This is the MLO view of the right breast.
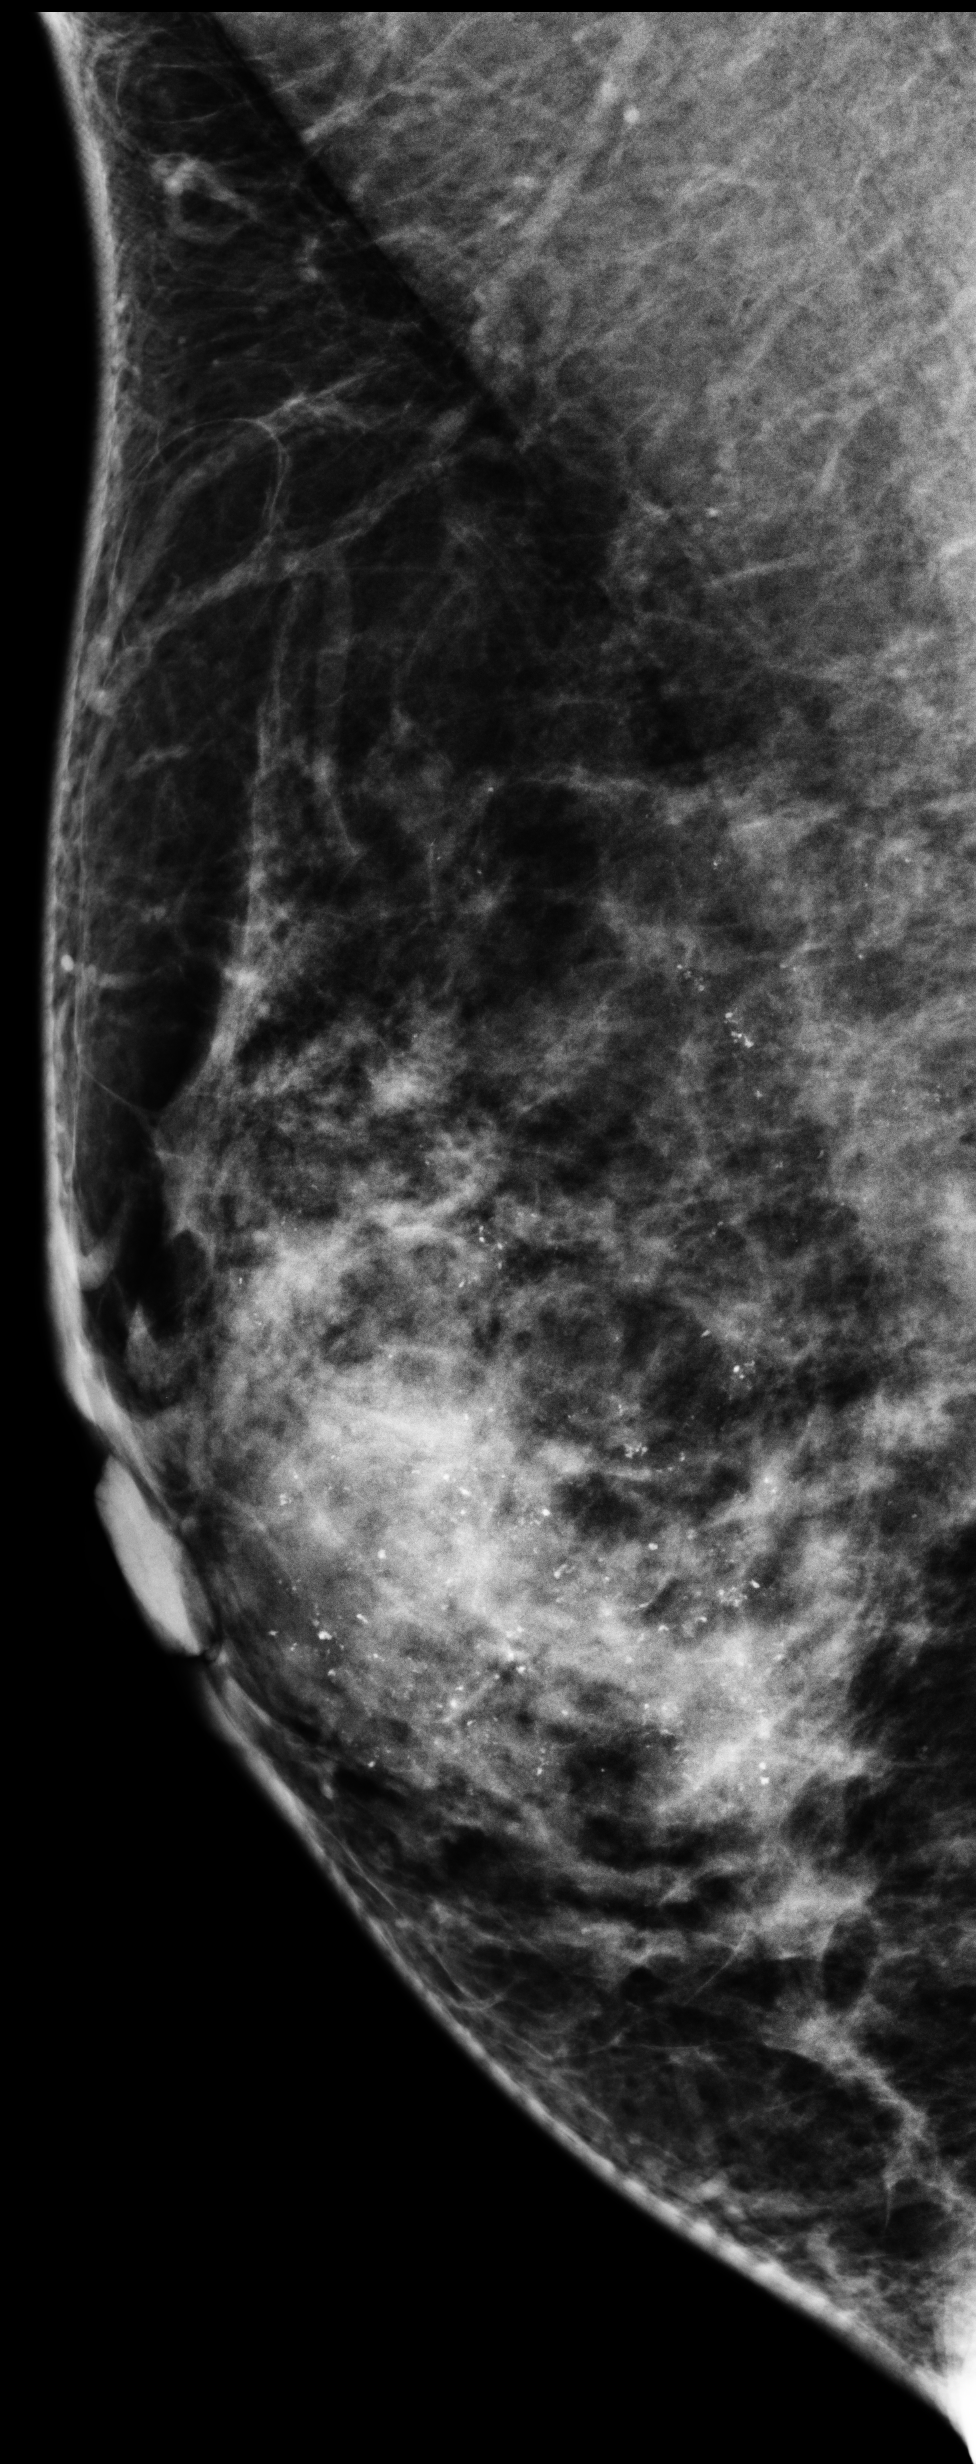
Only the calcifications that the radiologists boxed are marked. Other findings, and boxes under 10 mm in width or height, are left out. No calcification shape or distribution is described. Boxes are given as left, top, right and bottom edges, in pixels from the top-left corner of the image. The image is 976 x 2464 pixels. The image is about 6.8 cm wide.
The radiologists marked microcalcifications: (left=201, top=809, right=947, bottom=1920).
The box measures about 52 x 78 mm (width x height).